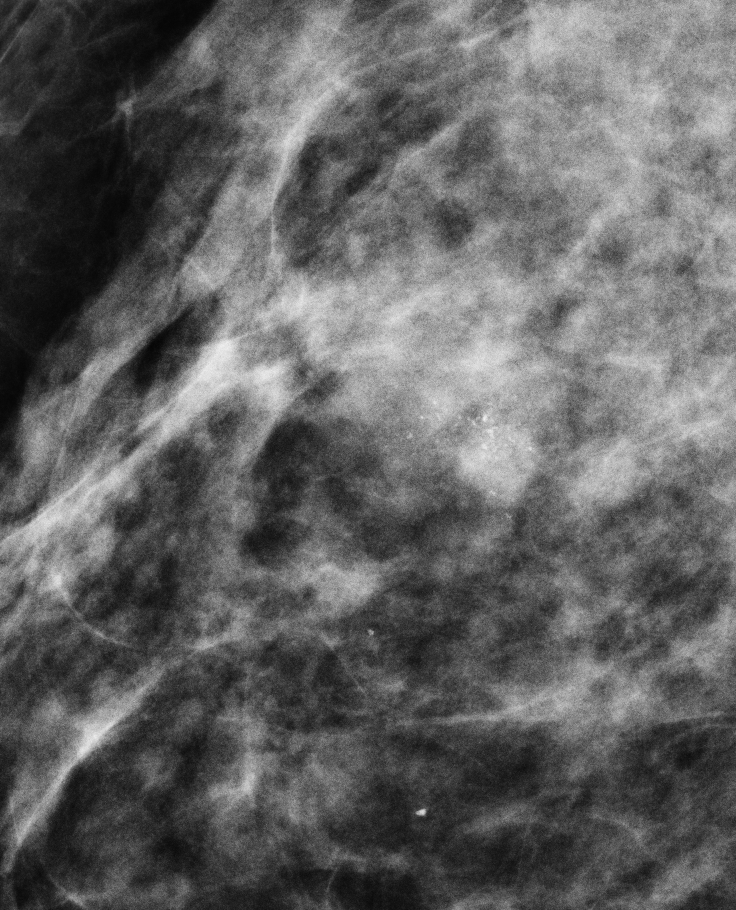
Cropped detail of a digital mammogram.
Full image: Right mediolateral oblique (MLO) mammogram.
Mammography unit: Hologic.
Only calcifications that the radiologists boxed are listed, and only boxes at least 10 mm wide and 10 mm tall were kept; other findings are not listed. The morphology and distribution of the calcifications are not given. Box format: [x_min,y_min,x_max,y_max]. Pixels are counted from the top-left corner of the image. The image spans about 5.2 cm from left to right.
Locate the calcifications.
In the image, one box marks calcifications, at [371,371,576,522].
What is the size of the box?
The box measures about 14 x 11 mm (width x height).